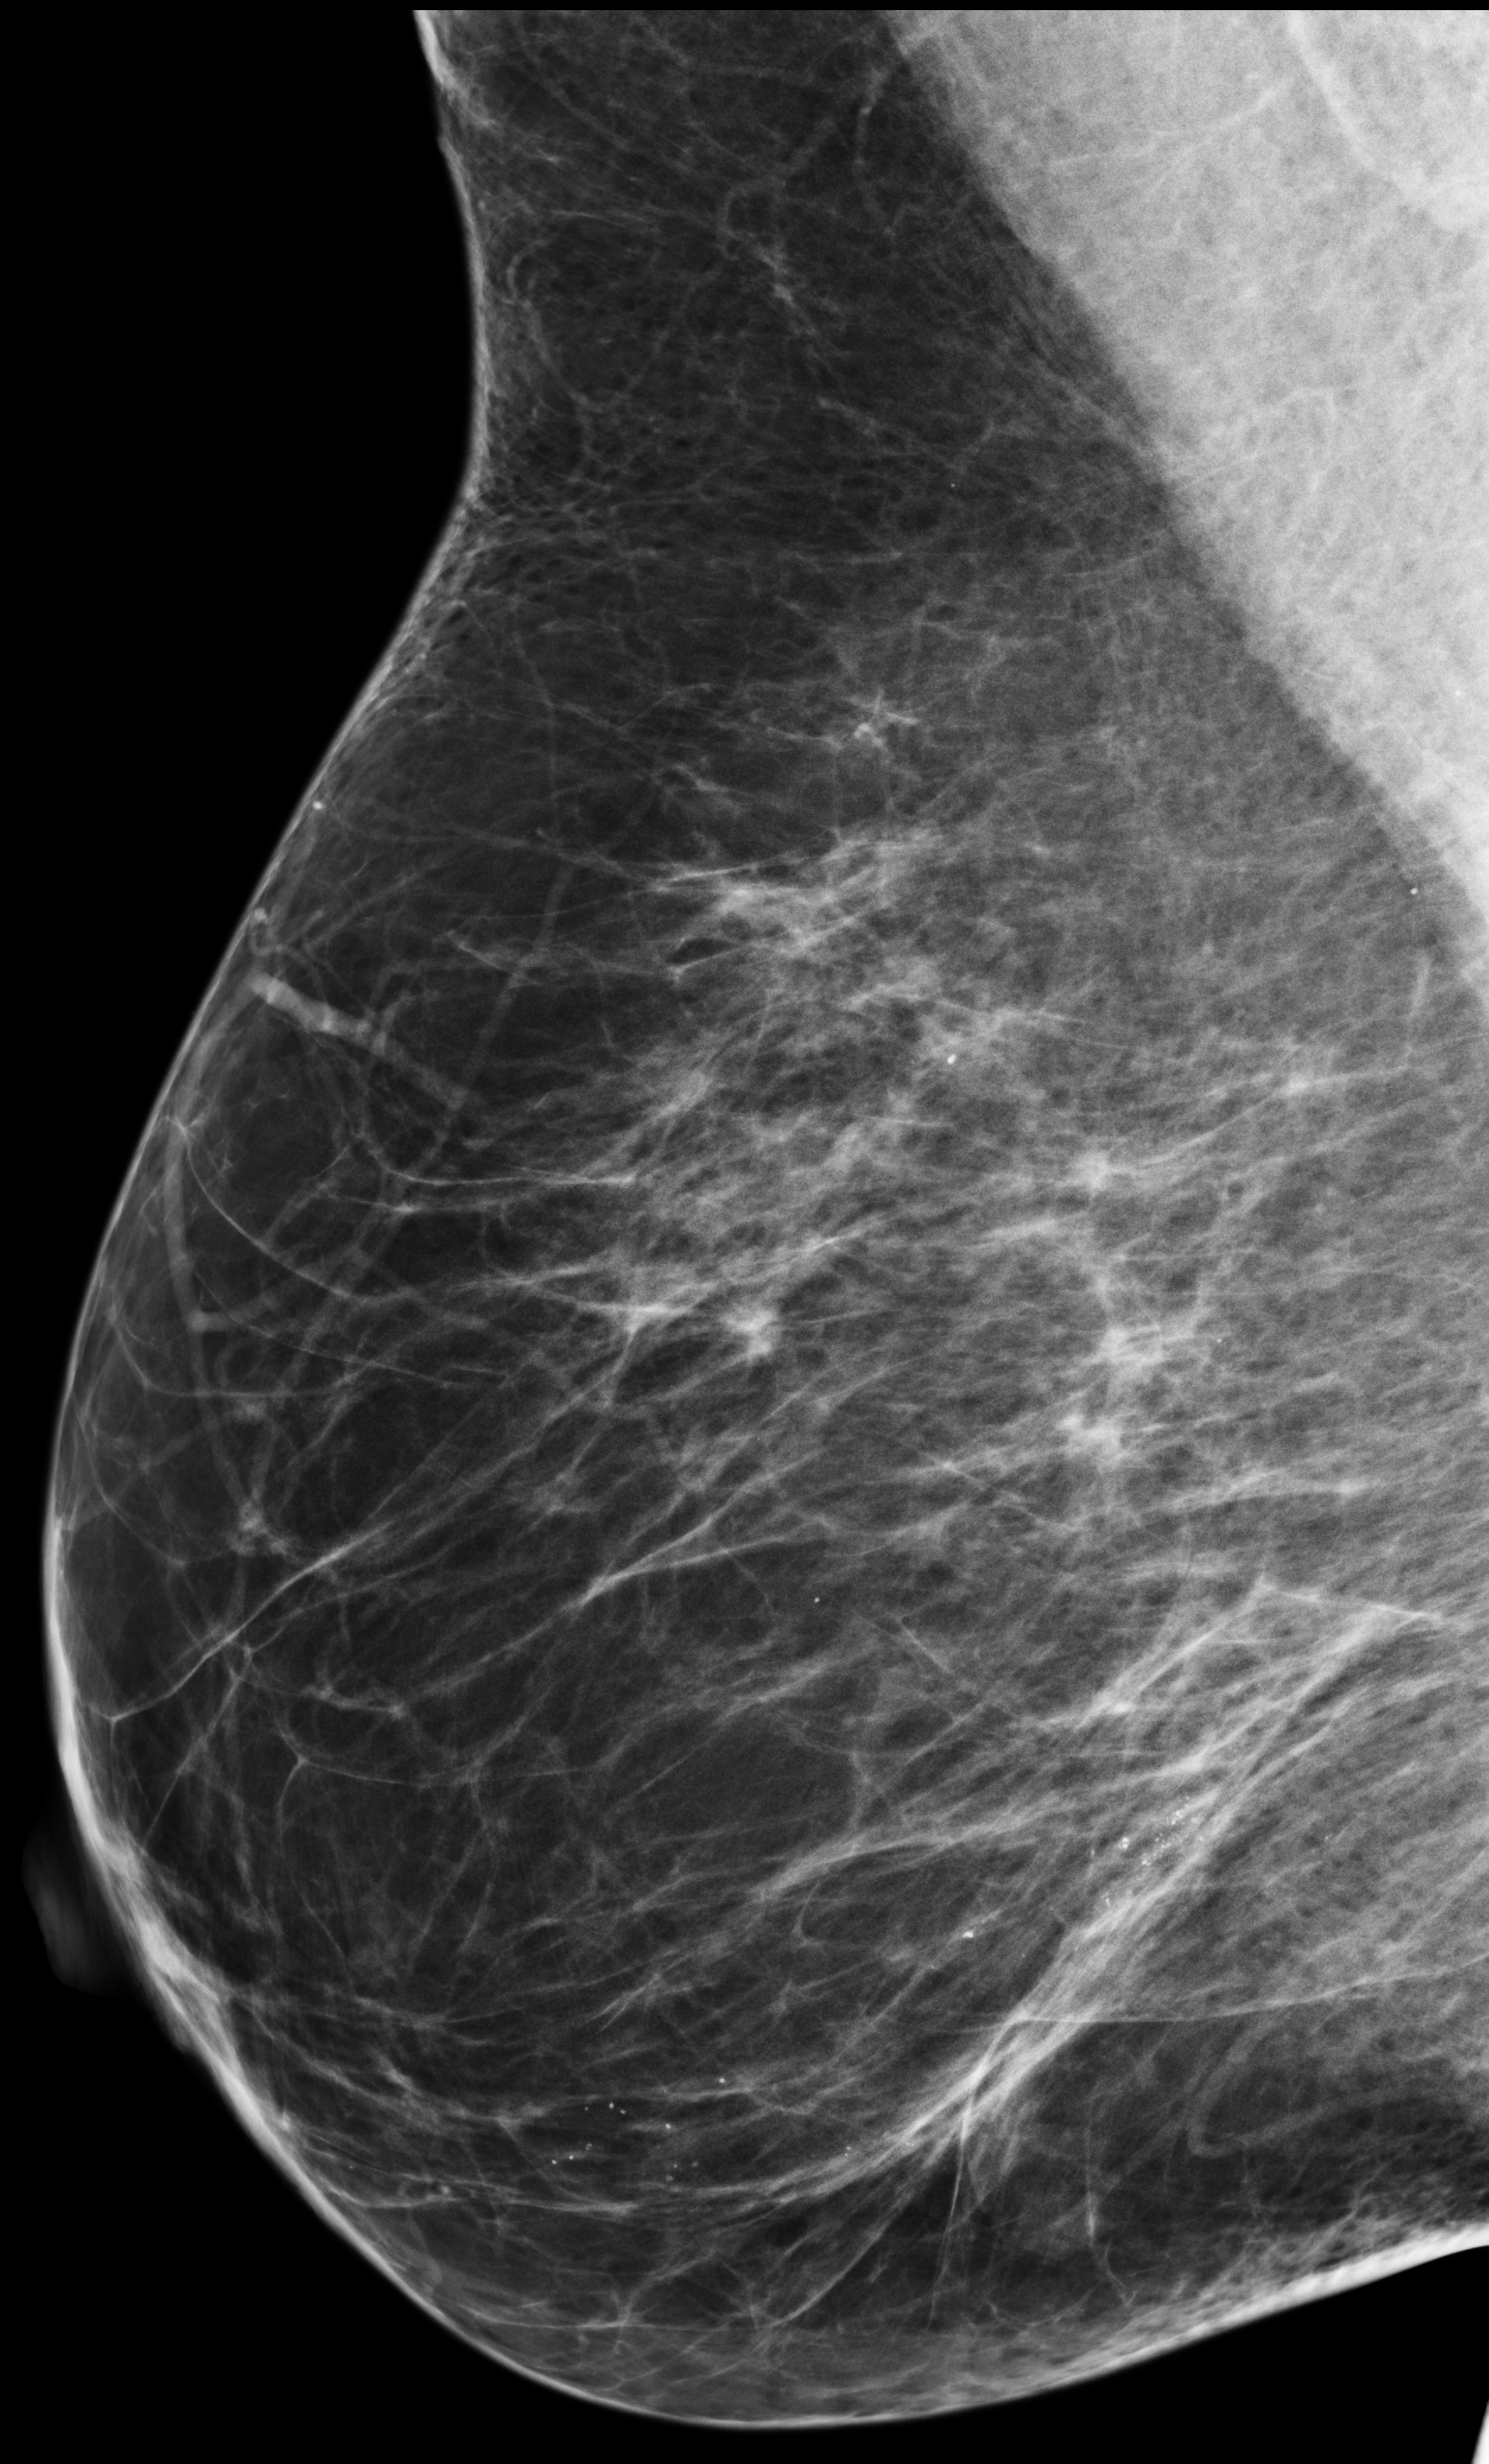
This is the MLO view of the right breast.
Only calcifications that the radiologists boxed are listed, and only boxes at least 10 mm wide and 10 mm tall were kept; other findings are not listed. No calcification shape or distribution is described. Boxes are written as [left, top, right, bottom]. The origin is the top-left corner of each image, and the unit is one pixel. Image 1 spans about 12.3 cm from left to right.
{"image": 1, "finding": "microcalcifications", "boxes": [[373, 1753, 1255, 2255]], "box_sizes": ["73 x 42 mm"]}
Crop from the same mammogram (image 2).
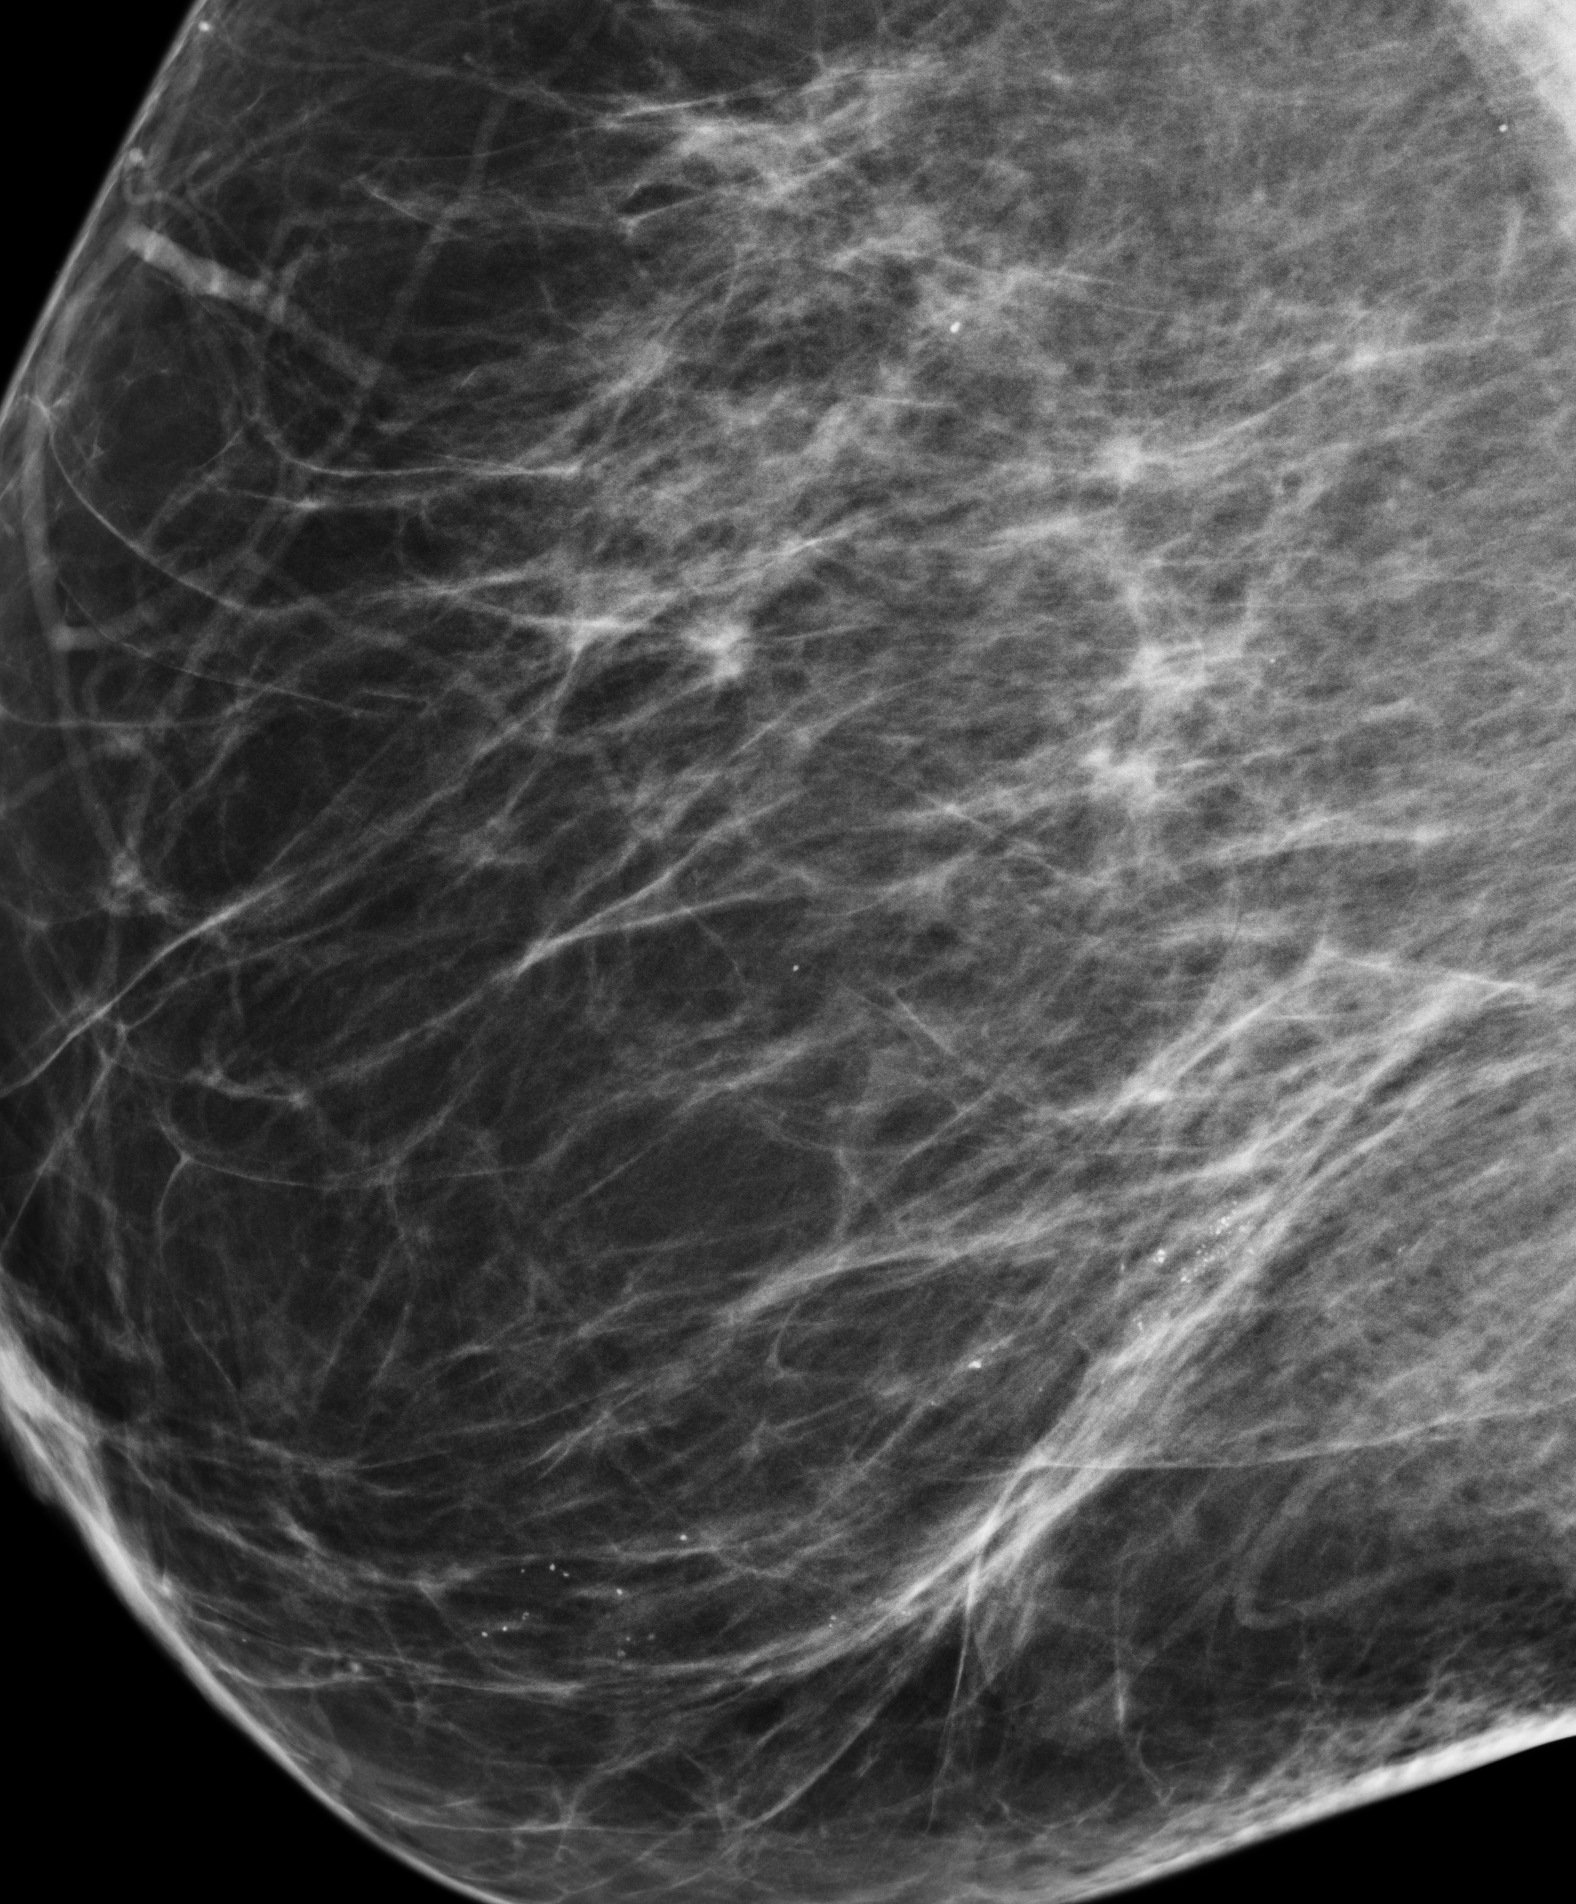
{"image": 2, "finding": "microcalcifications", "boxes": [[270, 1150, 1315, 1744]]}